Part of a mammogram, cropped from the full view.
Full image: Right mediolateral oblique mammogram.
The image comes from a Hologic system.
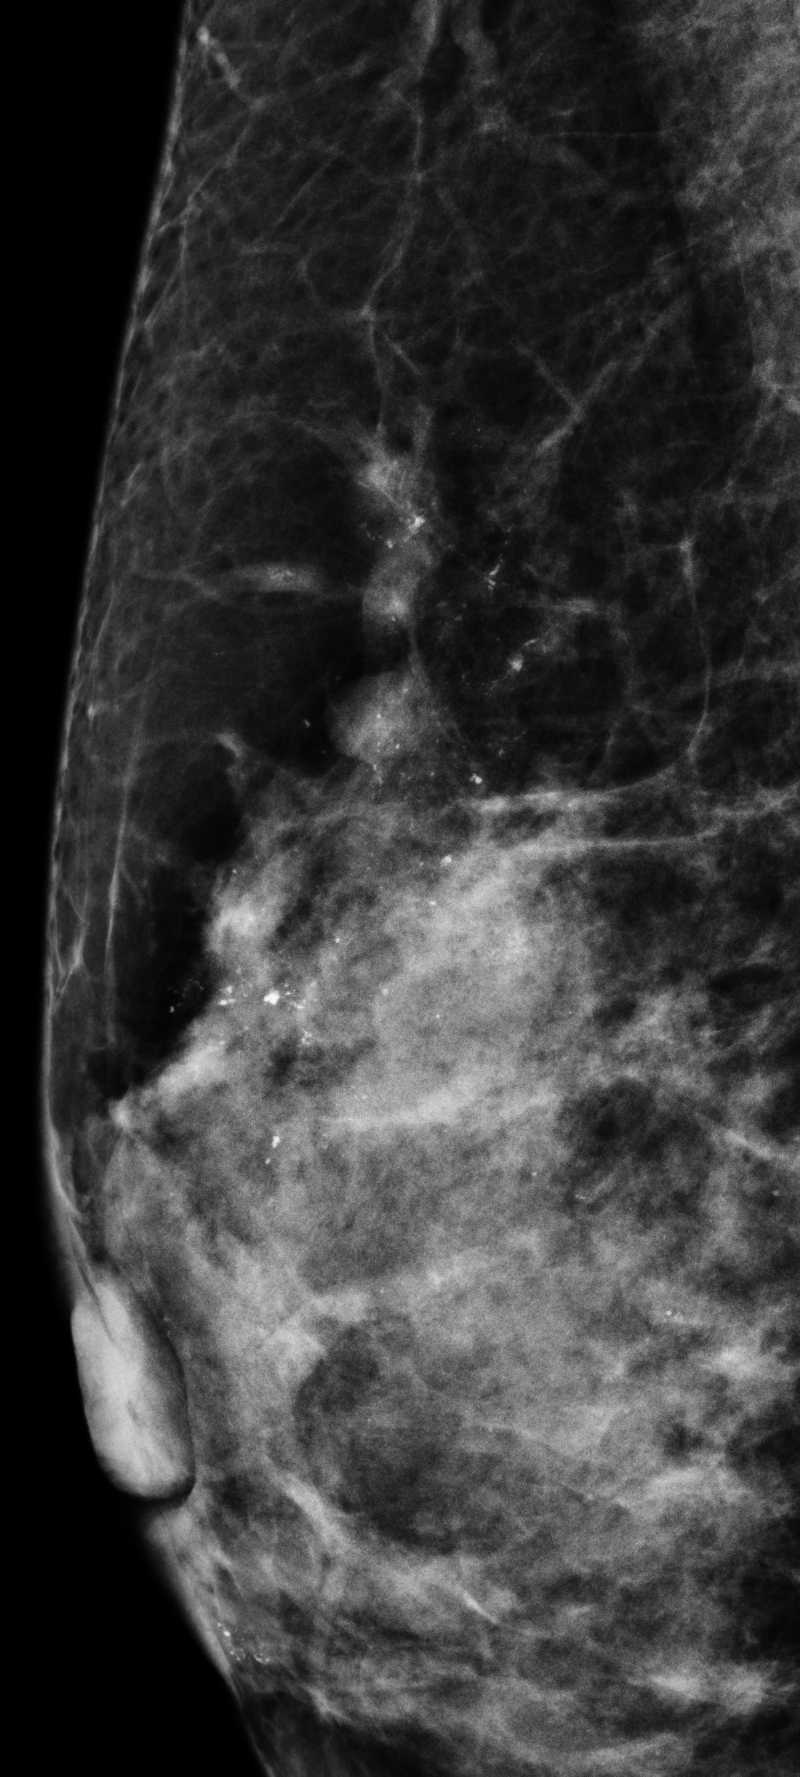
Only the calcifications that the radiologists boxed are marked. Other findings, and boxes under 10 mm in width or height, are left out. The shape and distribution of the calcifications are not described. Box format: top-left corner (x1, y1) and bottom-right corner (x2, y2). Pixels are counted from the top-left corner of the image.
{"finding": "calcifications", "boxes": [{"x1": 160, "y1": 437, "x2": 533, "y2": 1155}]}